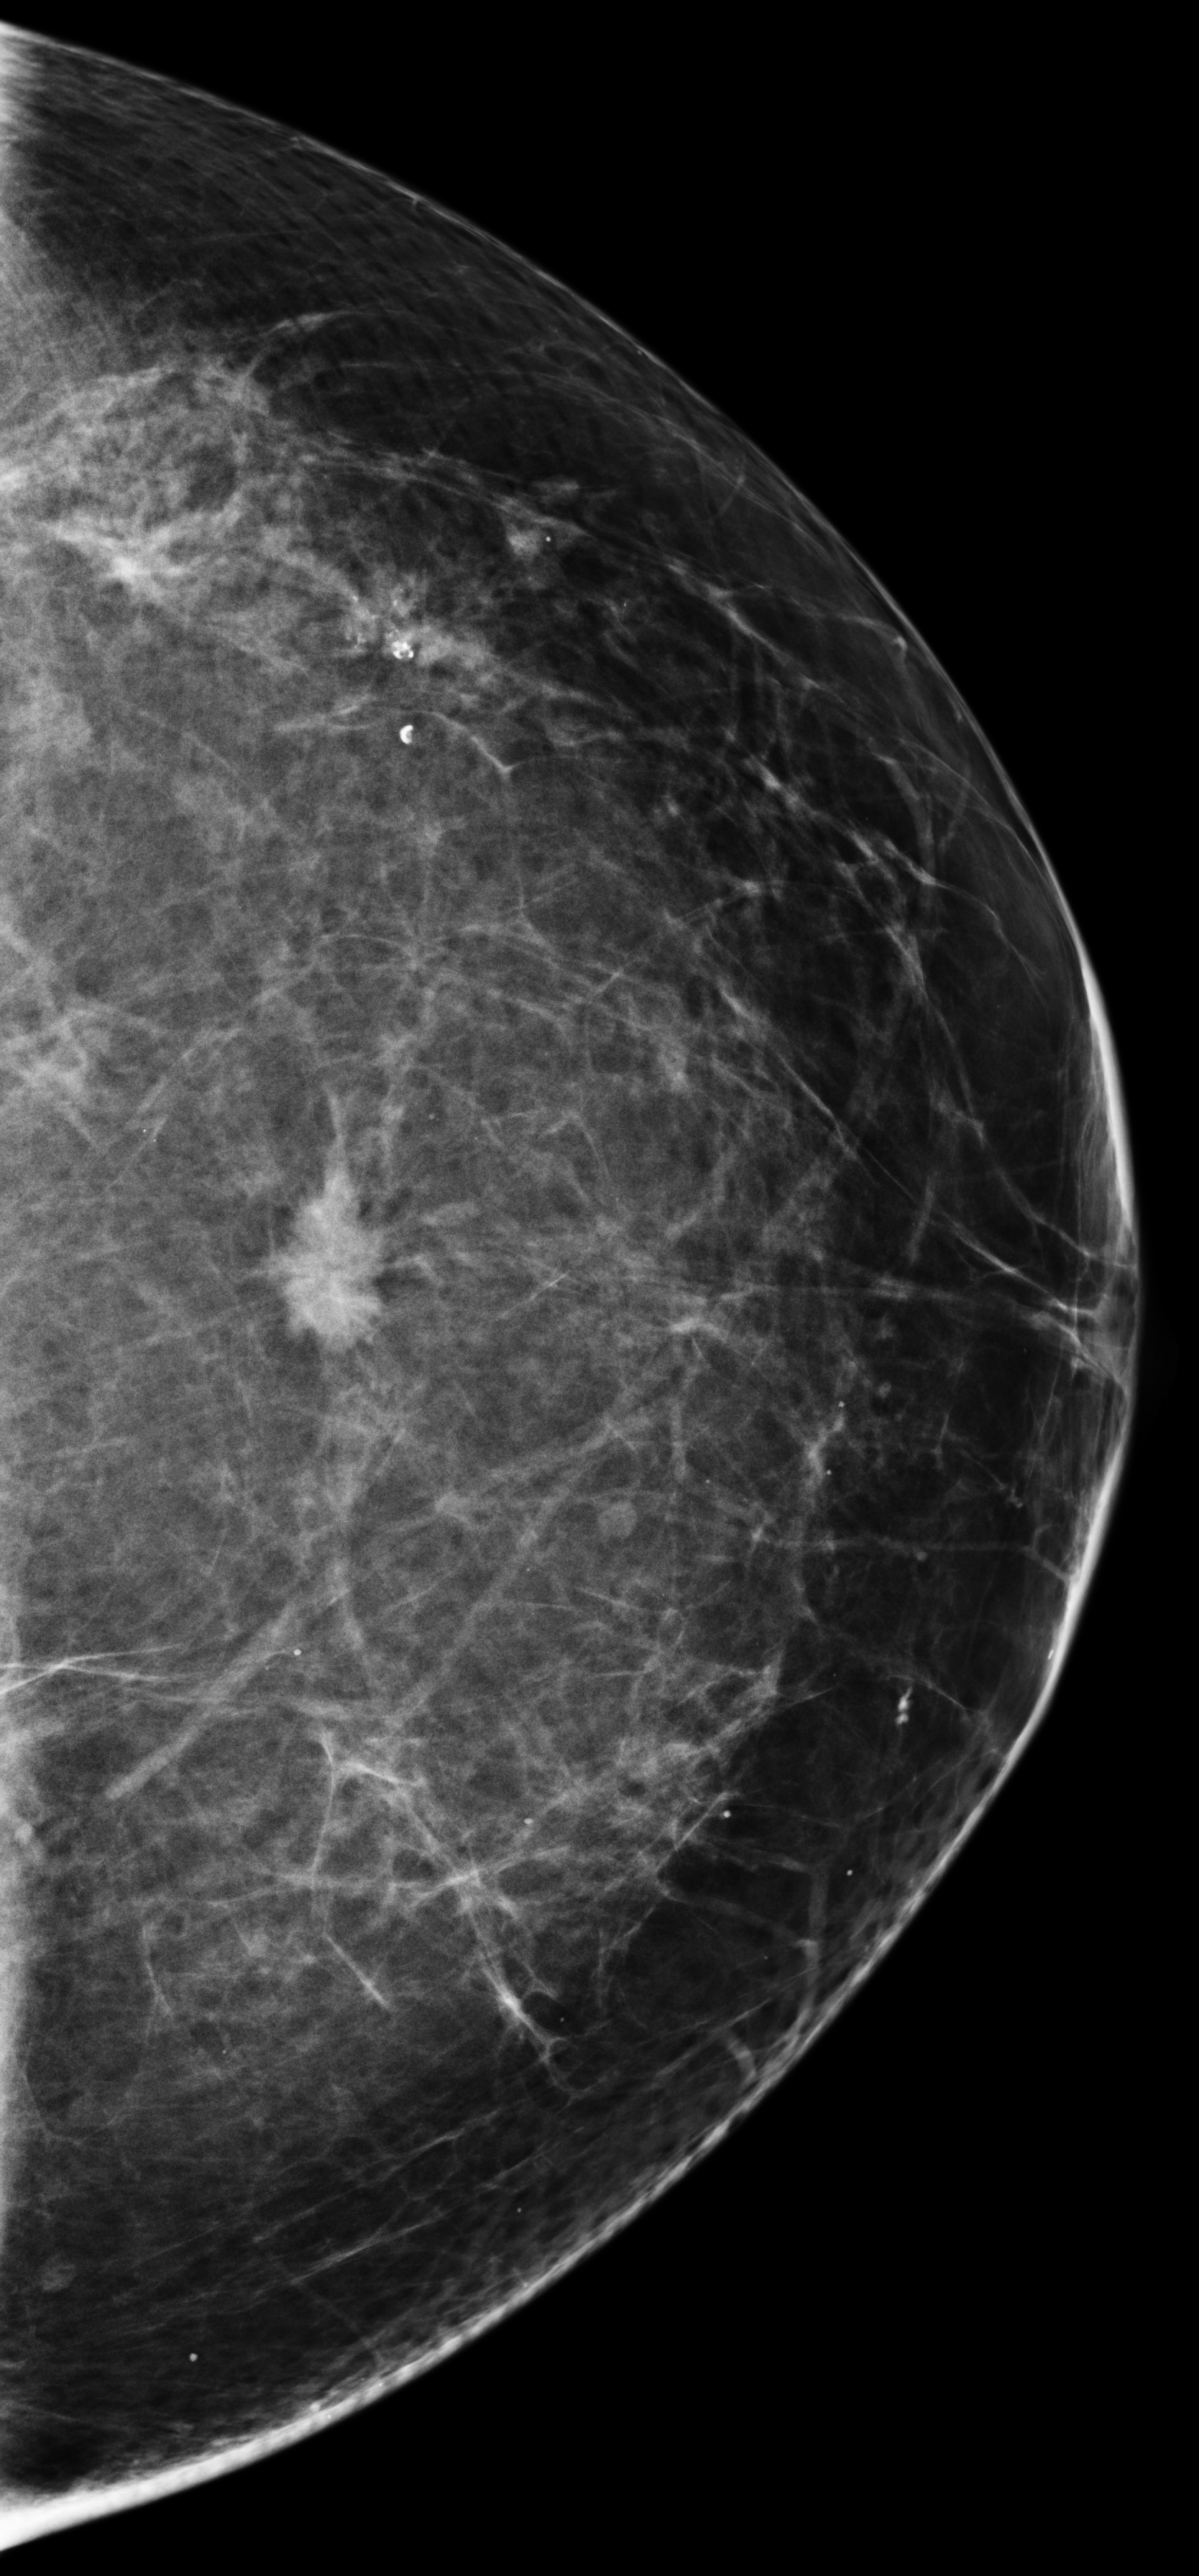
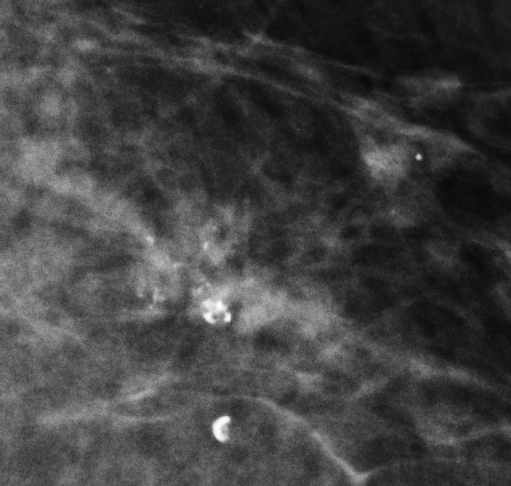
CC view, left breast, digital mammogram.
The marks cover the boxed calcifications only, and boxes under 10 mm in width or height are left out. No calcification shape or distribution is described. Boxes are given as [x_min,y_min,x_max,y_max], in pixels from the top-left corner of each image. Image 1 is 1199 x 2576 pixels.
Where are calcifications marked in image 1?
Marked in image 1: microcalcifications, at [312,553,456,672].
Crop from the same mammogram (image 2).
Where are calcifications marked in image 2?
In image 2, one box marks microcalcifications, at [90,176,290,342].